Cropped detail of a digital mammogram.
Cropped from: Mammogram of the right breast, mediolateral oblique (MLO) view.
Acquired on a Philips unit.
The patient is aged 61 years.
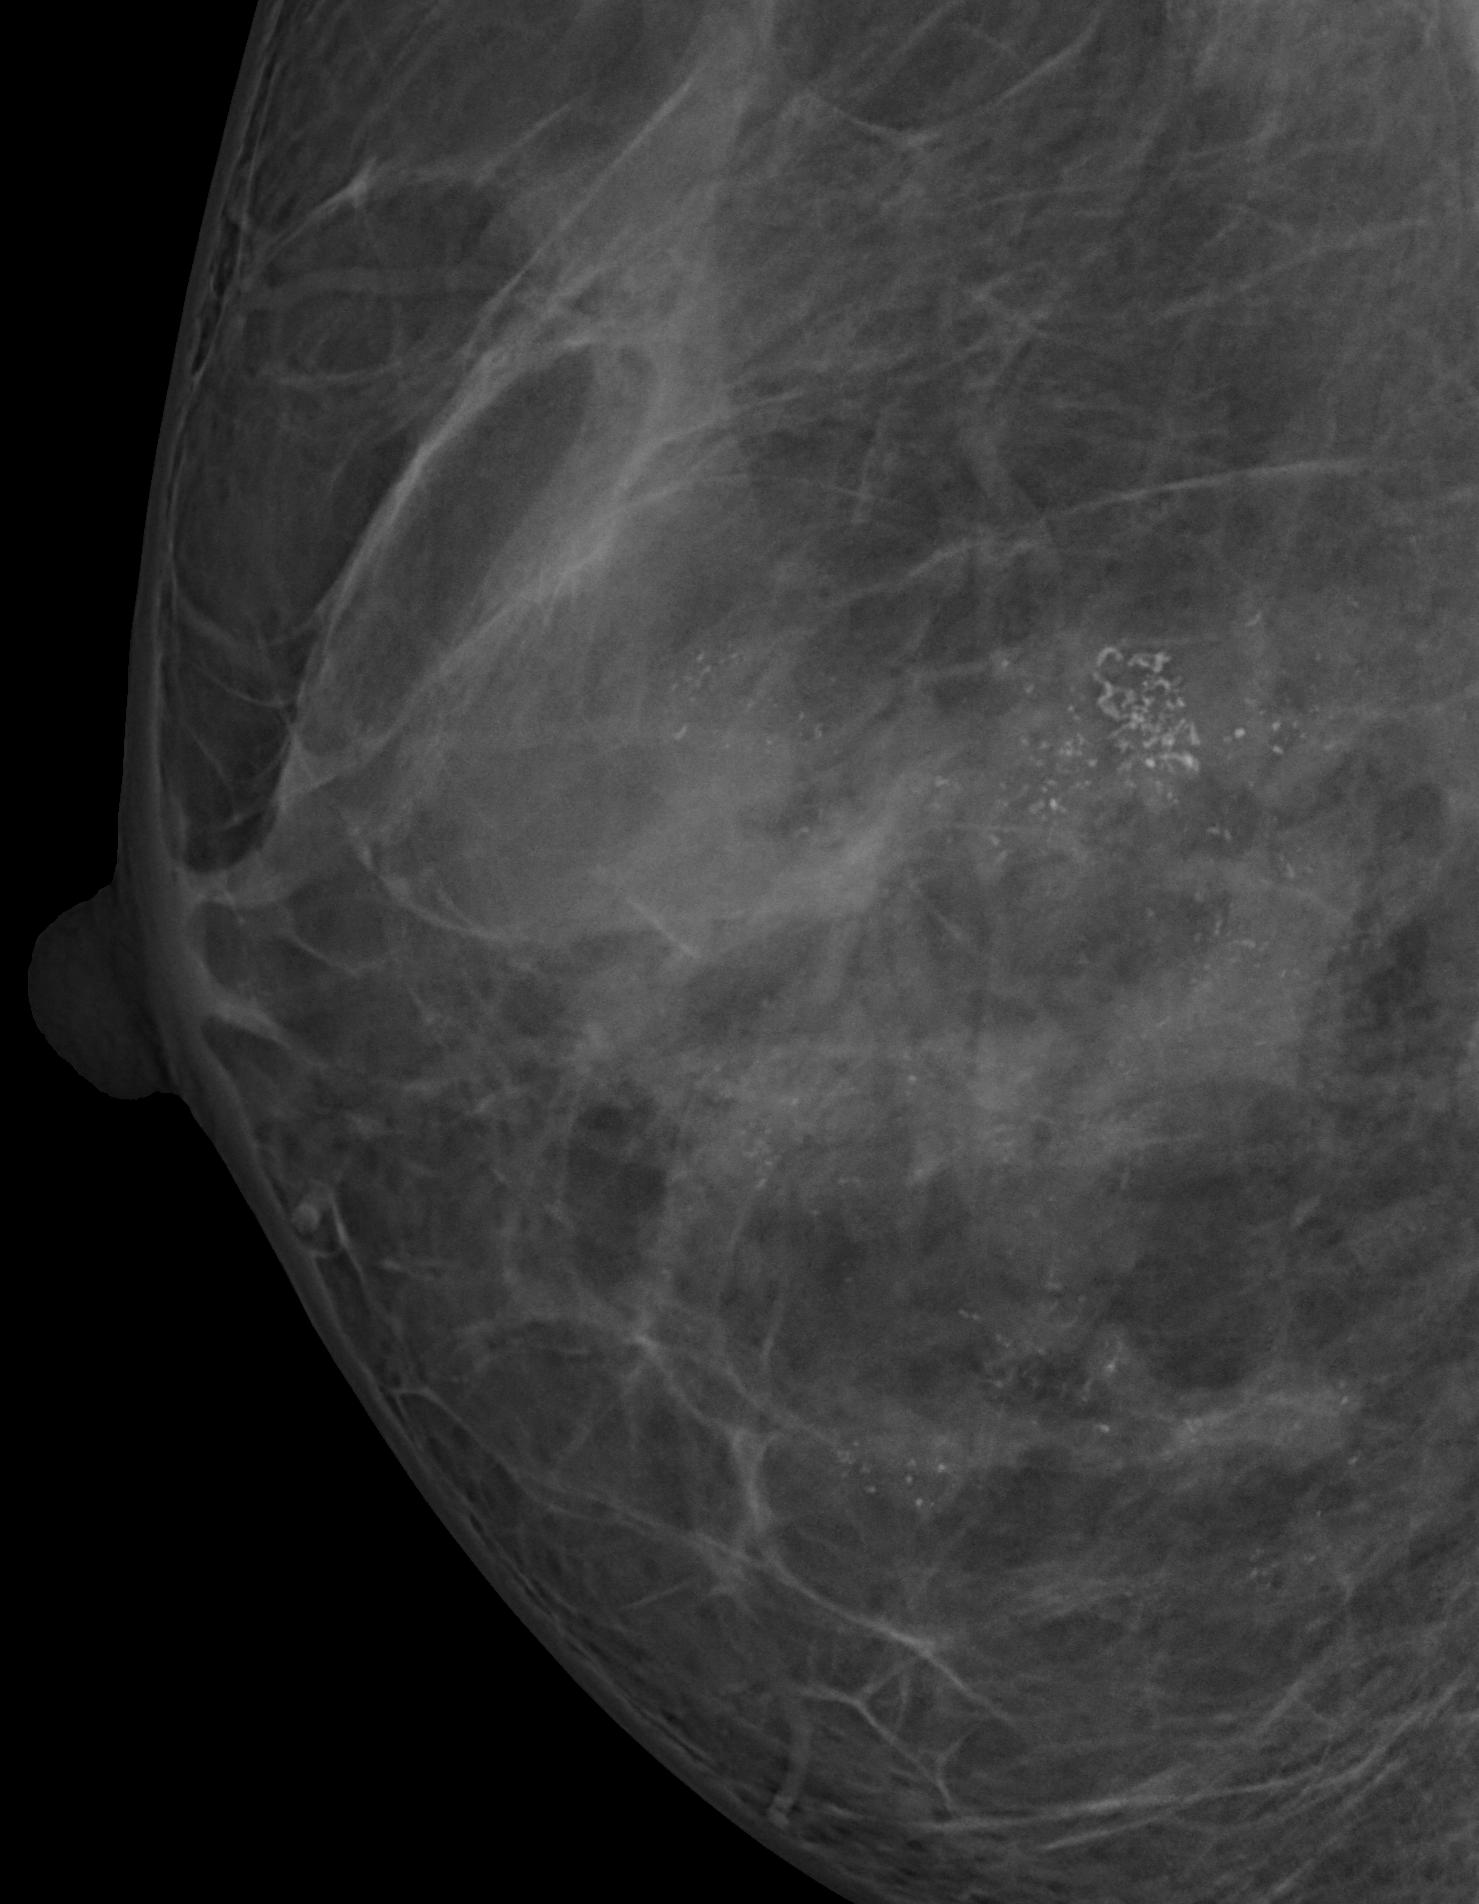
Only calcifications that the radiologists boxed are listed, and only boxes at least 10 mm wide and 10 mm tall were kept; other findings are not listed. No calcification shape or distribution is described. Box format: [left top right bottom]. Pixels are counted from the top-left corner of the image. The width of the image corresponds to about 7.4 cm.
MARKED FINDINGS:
In the image, one box marks microcalcifications, at [241 579 1395 1597].
The box measures about 58 x 51 mm (width x height).